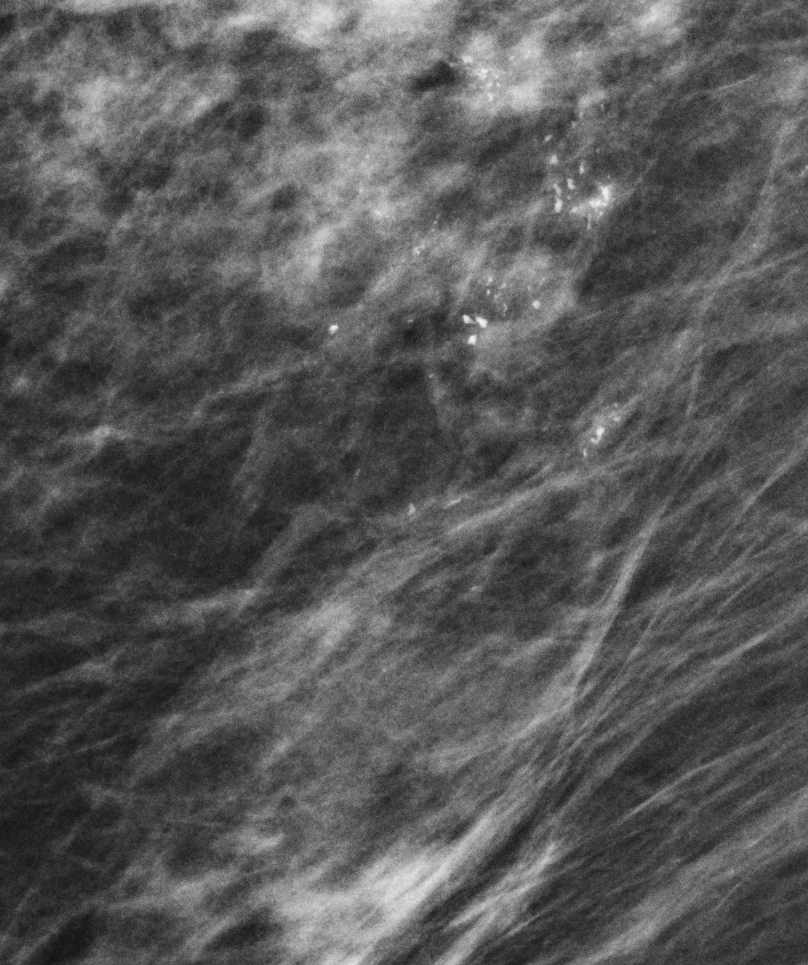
This image is cropped from a mammogram.
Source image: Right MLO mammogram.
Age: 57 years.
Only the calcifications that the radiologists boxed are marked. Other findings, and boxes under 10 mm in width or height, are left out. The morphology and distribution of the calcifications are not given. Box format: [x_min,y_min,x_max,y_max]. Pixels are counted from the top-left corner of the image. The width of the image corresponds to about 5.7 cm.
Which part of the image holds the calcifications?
The radiologists marked calcifications: [402,120,673,467].
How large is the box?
The box measures about 19 x 24 mm (width x height).